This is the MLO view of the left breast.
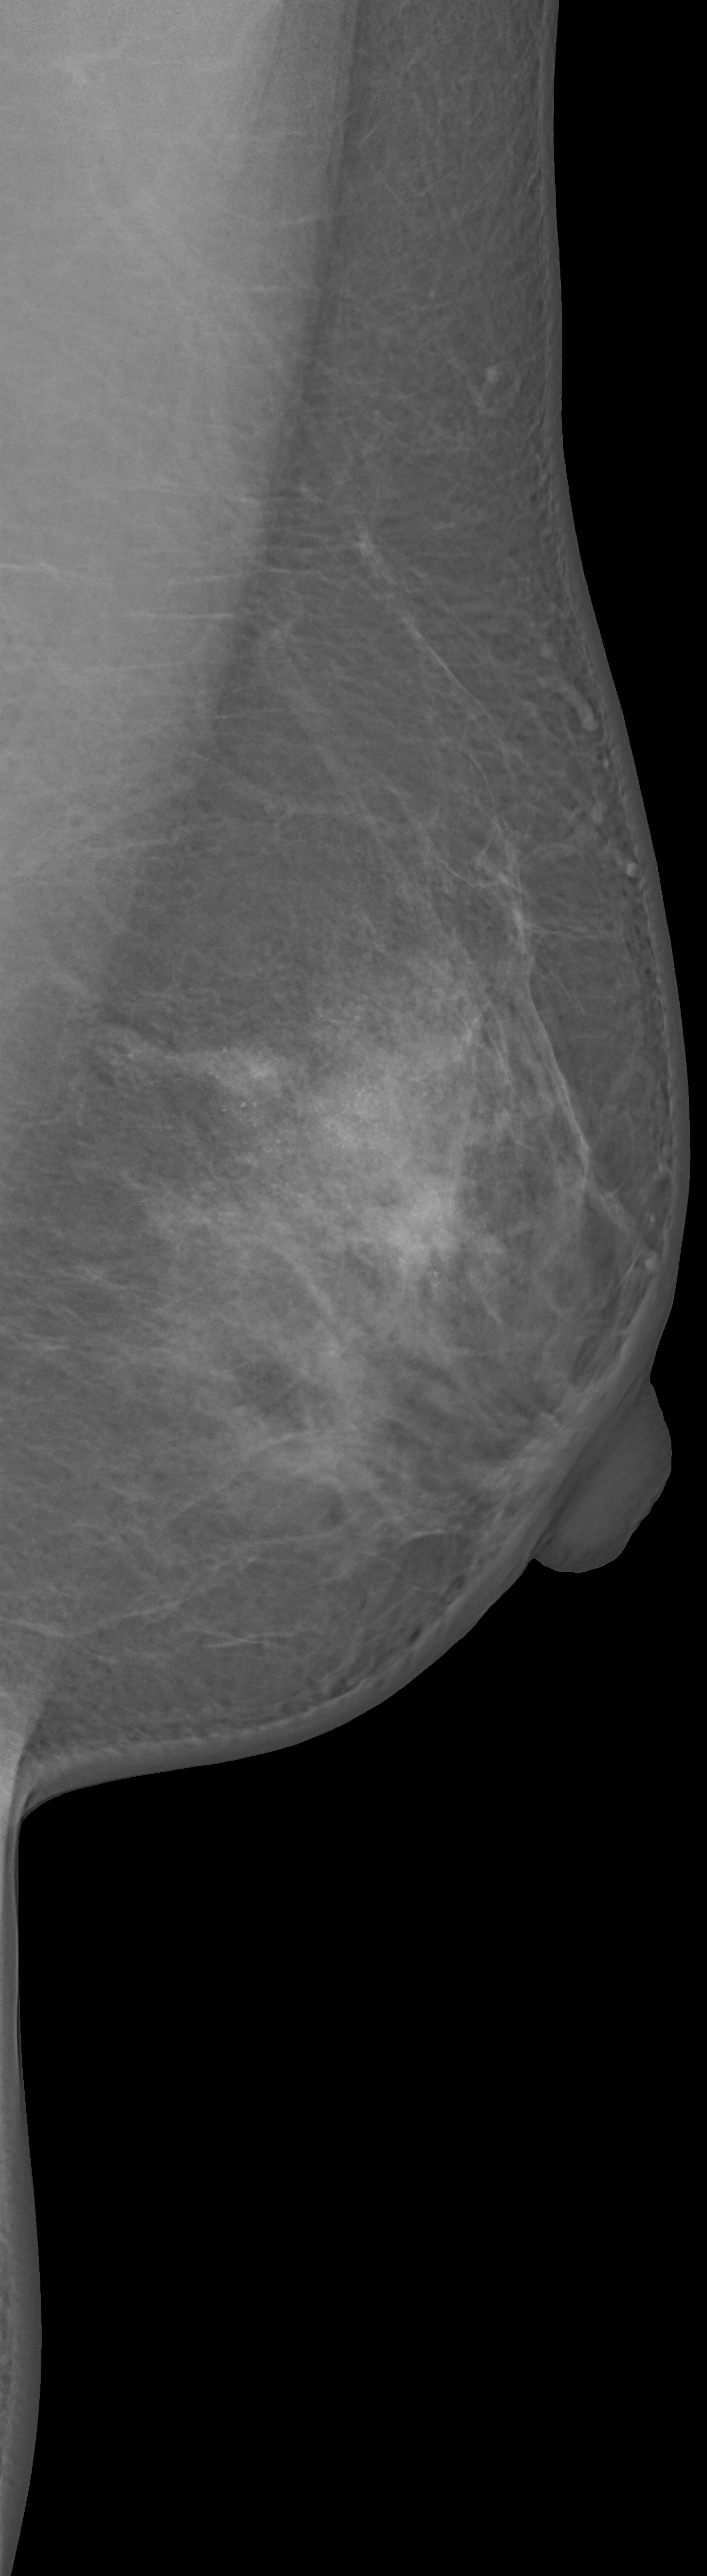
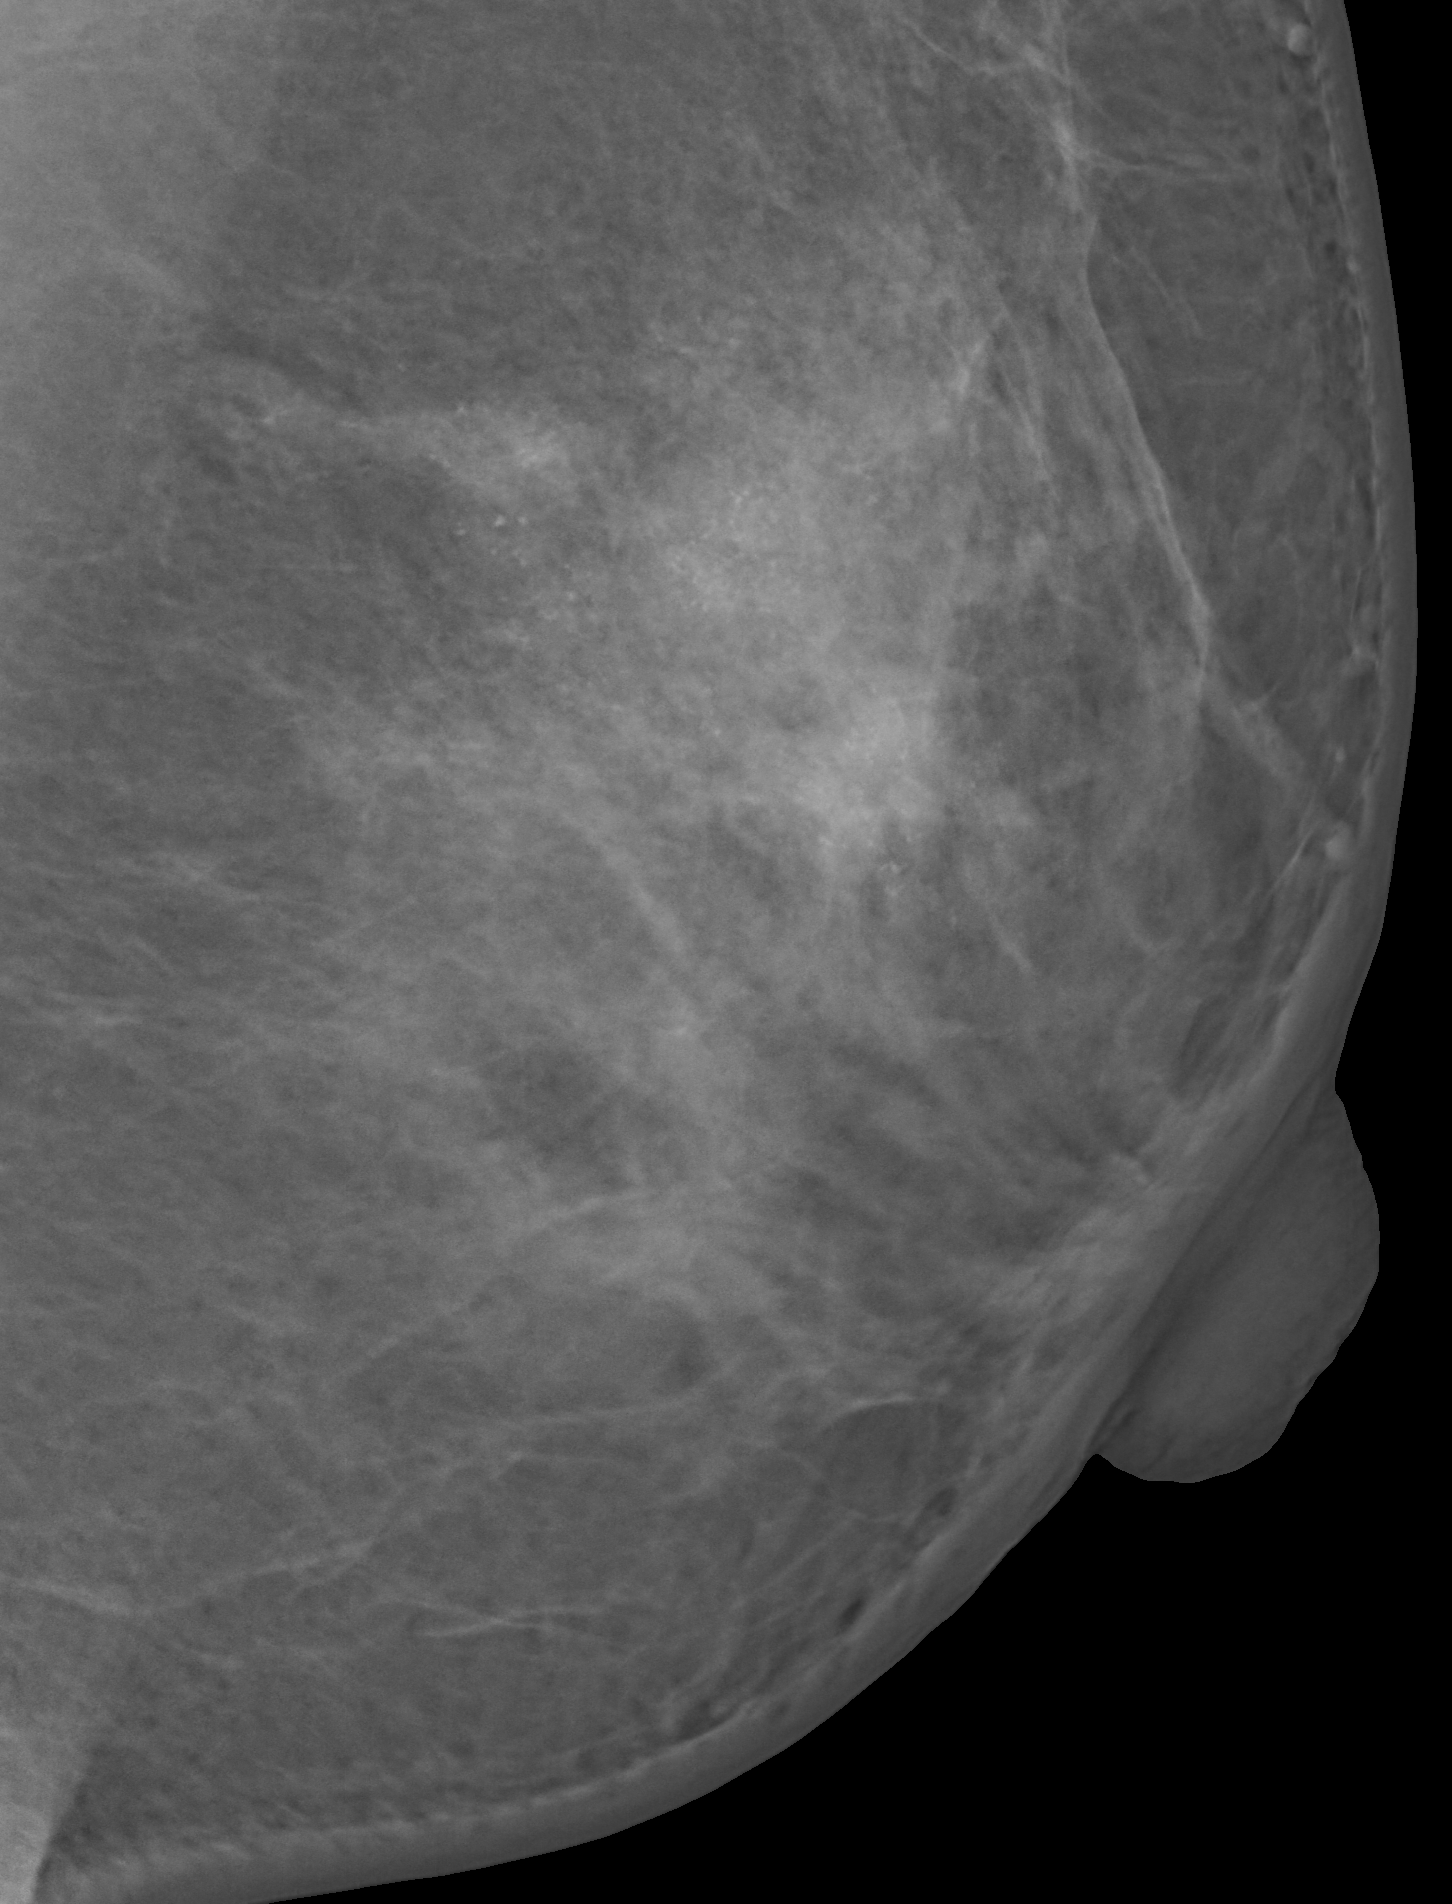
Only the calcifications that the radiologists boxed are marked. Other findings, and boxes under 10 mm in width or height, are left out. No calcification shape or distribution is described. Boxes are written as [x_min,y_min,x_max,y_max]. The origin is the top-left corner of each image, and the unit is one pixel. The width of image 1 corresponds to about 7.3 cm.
{"image": 1, "finding": "microcalcifications", "boxes": [[112,1018,508,1300]], "box_sizes": ["41 x 29 mm"]}
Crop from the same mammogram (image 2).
{"image": 2, "finding": "microcalcifications", "boxes": [[230,343,1044,923]]}